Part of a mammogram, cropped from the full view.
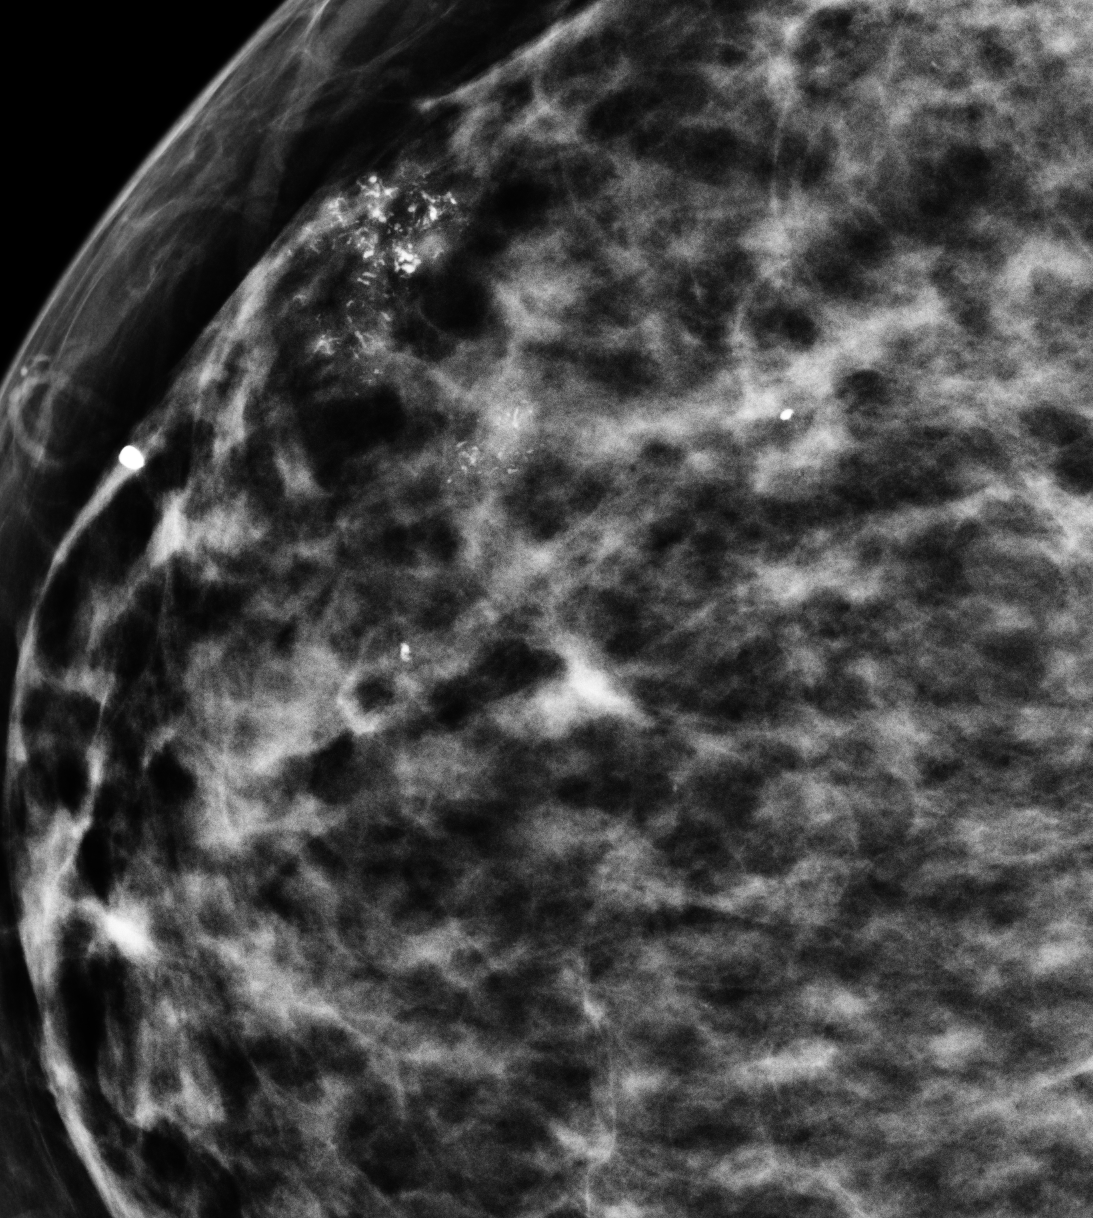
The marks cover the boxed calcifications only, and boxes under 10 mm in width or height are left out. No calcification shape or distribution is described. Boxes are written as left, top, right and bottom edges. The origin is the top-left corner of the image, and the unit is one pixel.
Calcifications are marked (two boxes): (left=257, top=165, right=493, bottom=363) and (left=449, top=391, right=609, bottom=549).